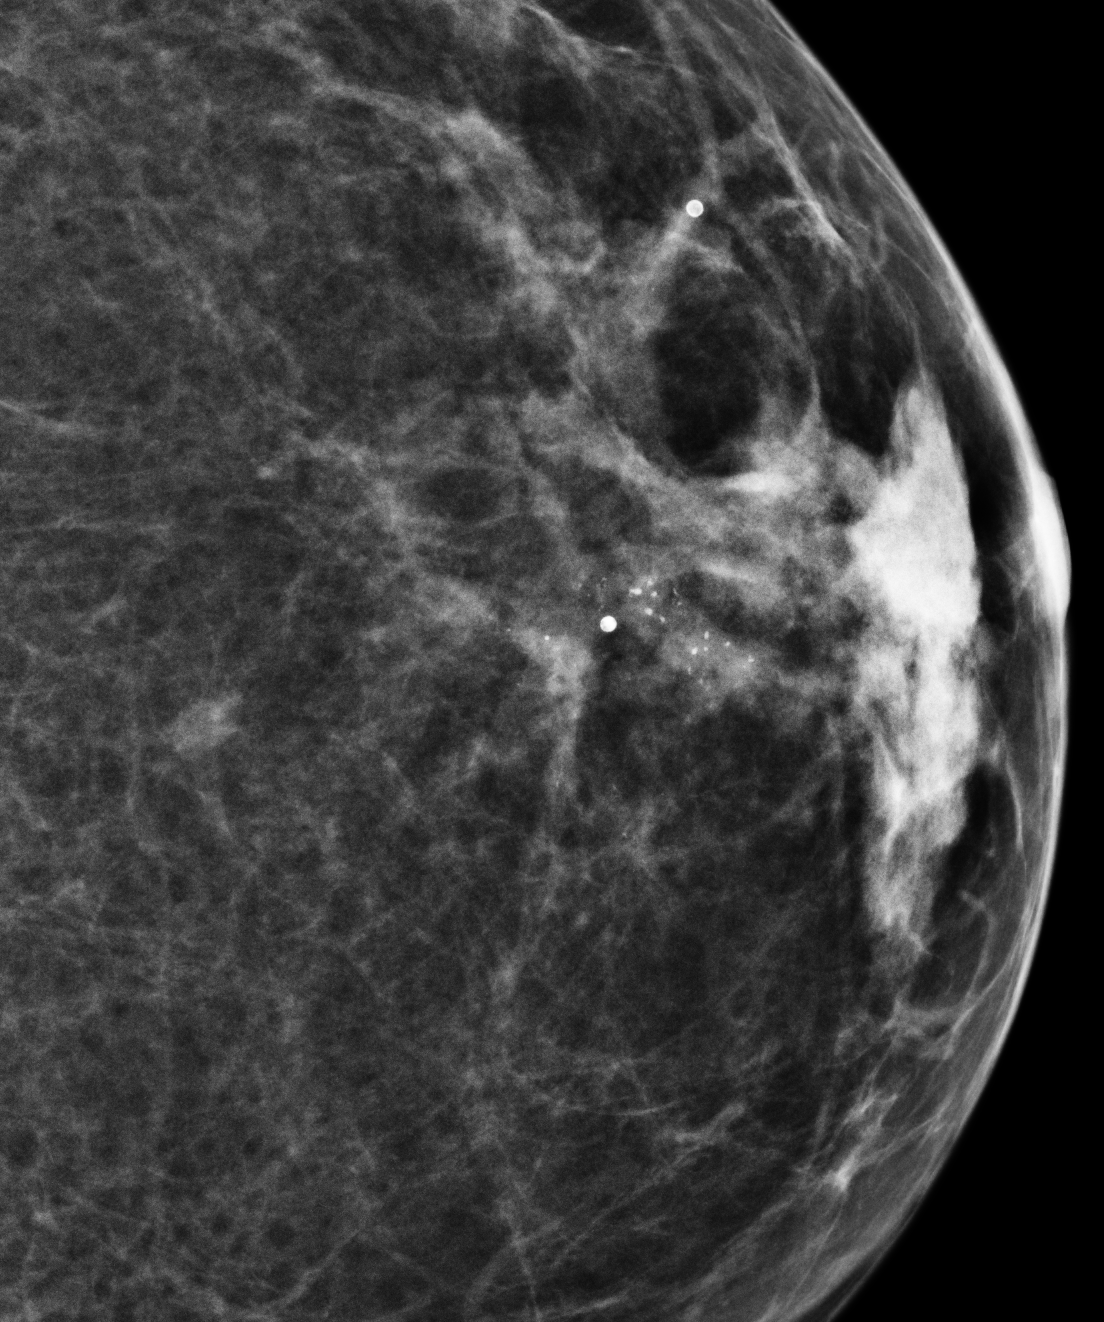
Close-up crop from a mammogram.
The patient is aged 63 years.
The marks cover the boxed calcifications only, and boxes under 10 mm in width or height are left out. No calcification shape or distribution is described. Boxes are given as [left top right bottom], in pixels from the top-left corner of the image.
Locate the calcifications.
In the image, one box marks calcifications, at [518 502 816 731].